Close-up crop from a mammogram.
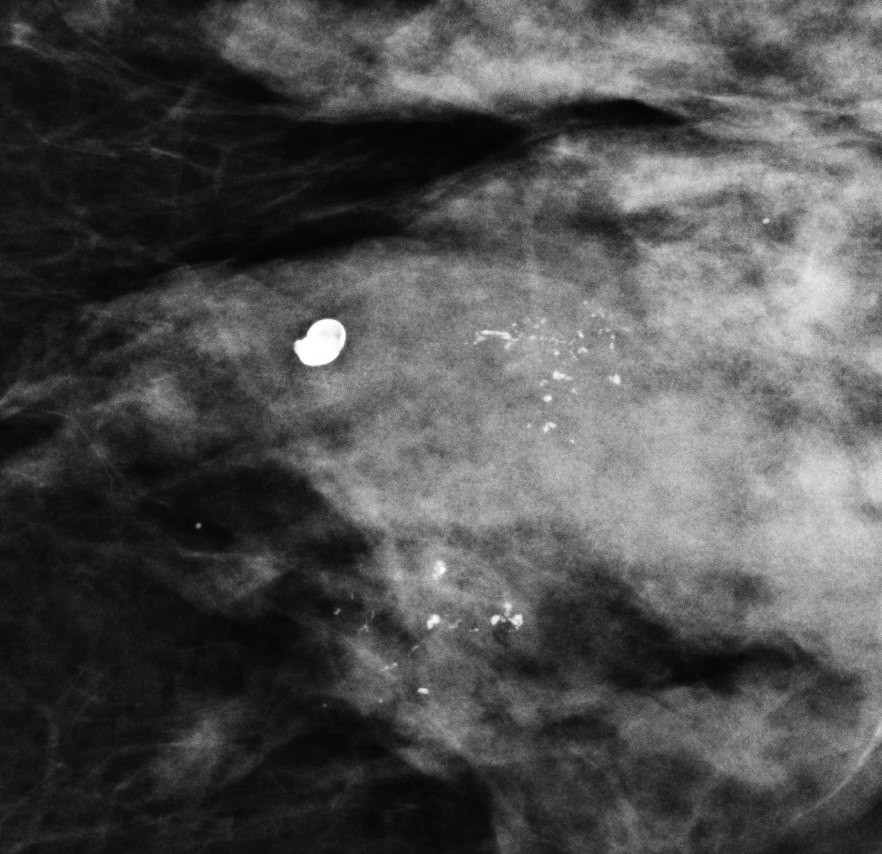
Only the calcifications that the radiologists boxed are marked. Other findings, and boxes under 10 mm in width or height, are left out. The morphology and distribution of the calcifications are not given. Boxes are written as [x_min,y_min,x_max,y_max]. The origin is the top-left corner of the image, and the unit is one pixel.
In the image, two boxes mark calcifications, at [344,541,533,727] and [465,286,623,455].